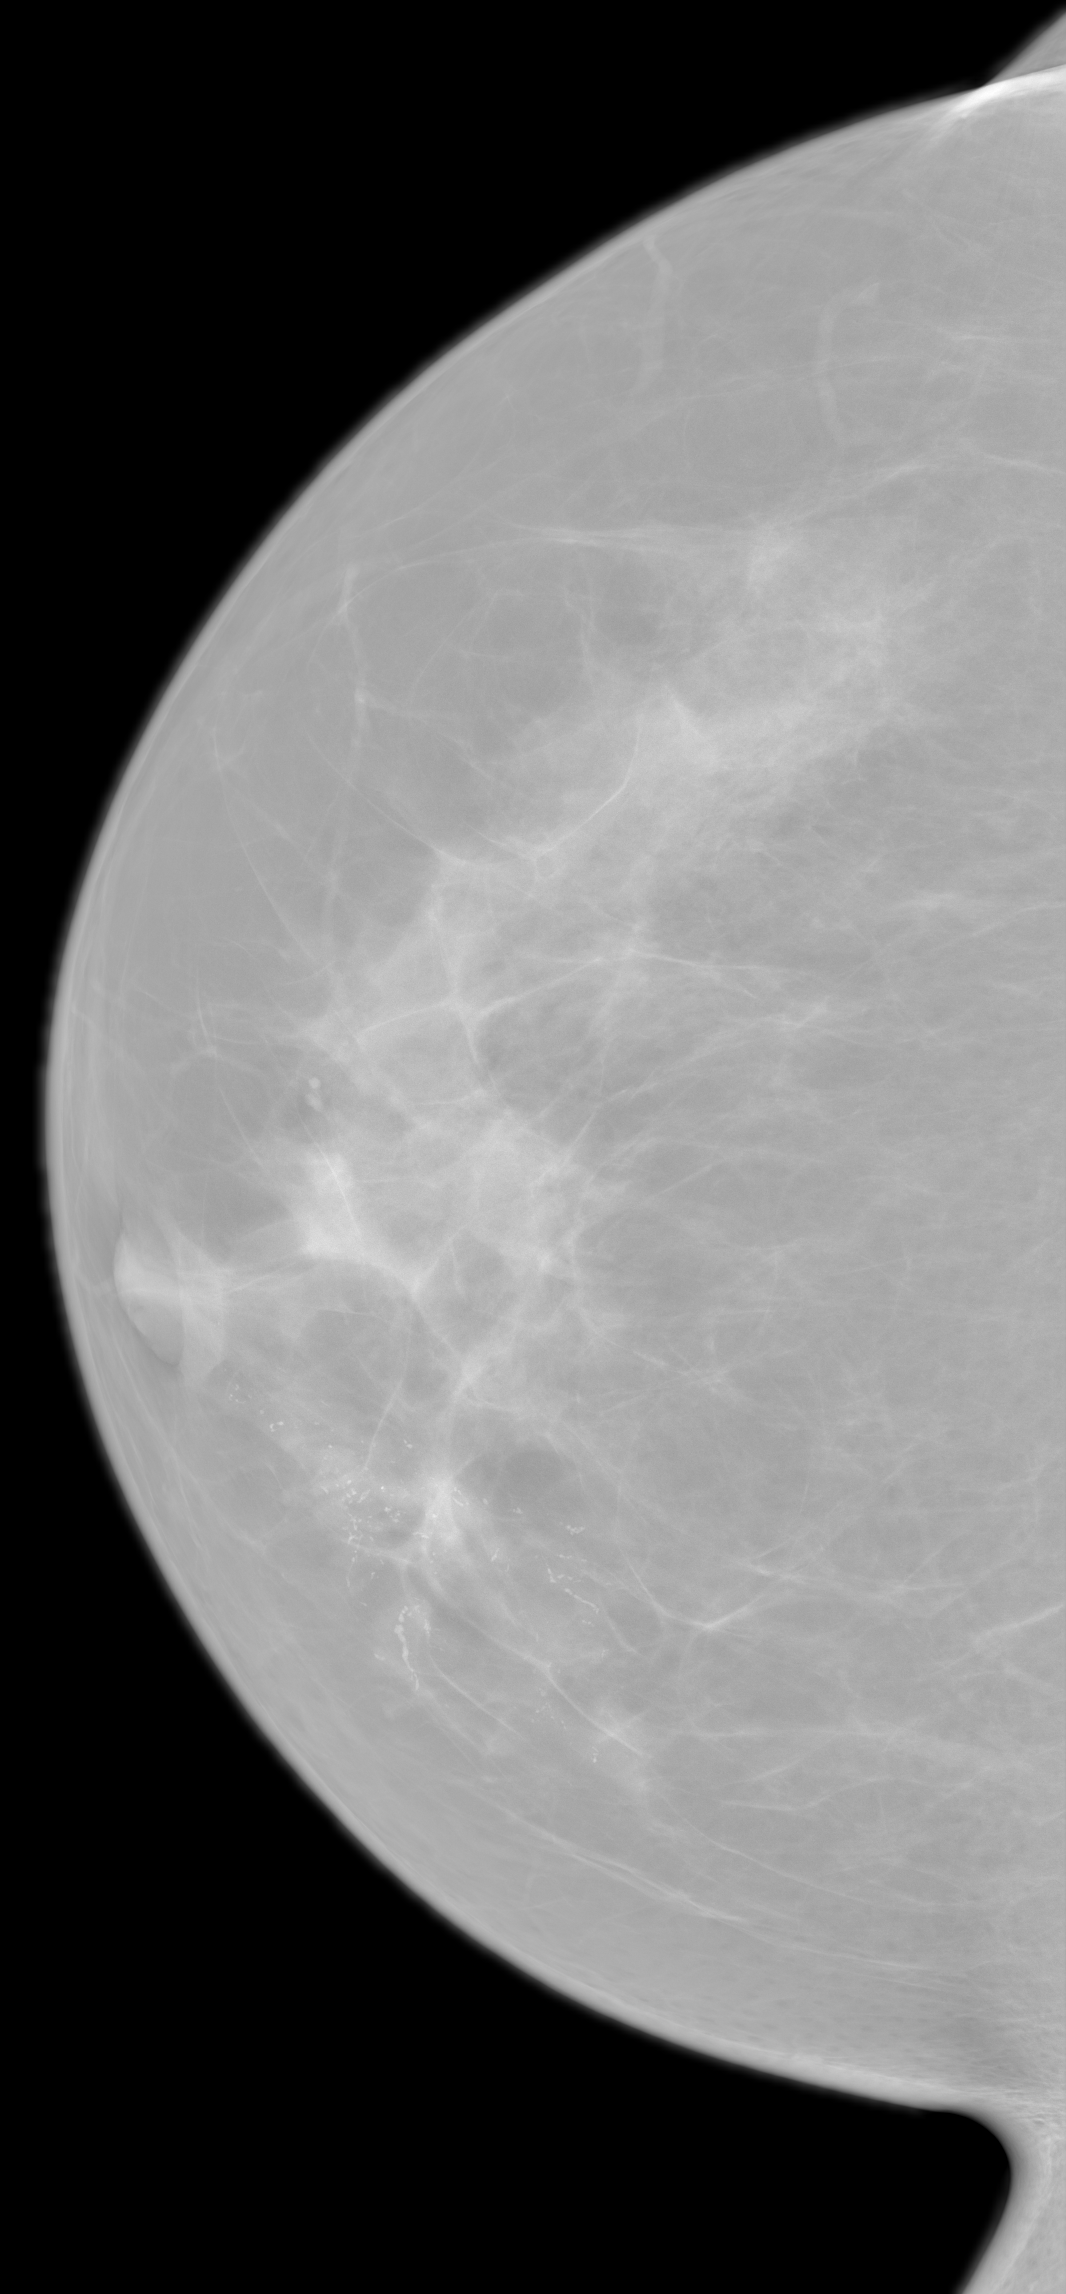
Mammogram of the right breast, craniocaudal (CC) view.
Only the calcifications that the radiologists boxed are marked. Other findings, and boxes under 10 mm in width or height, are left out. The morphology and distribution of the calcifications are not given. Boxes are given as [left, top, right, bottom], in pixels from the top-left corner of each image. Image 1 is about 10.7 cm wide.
The radiologists marked microcalcifications in image 1: [197, 1366, 673, 1786].
The box measures about 48 x 42 mm (width x height).
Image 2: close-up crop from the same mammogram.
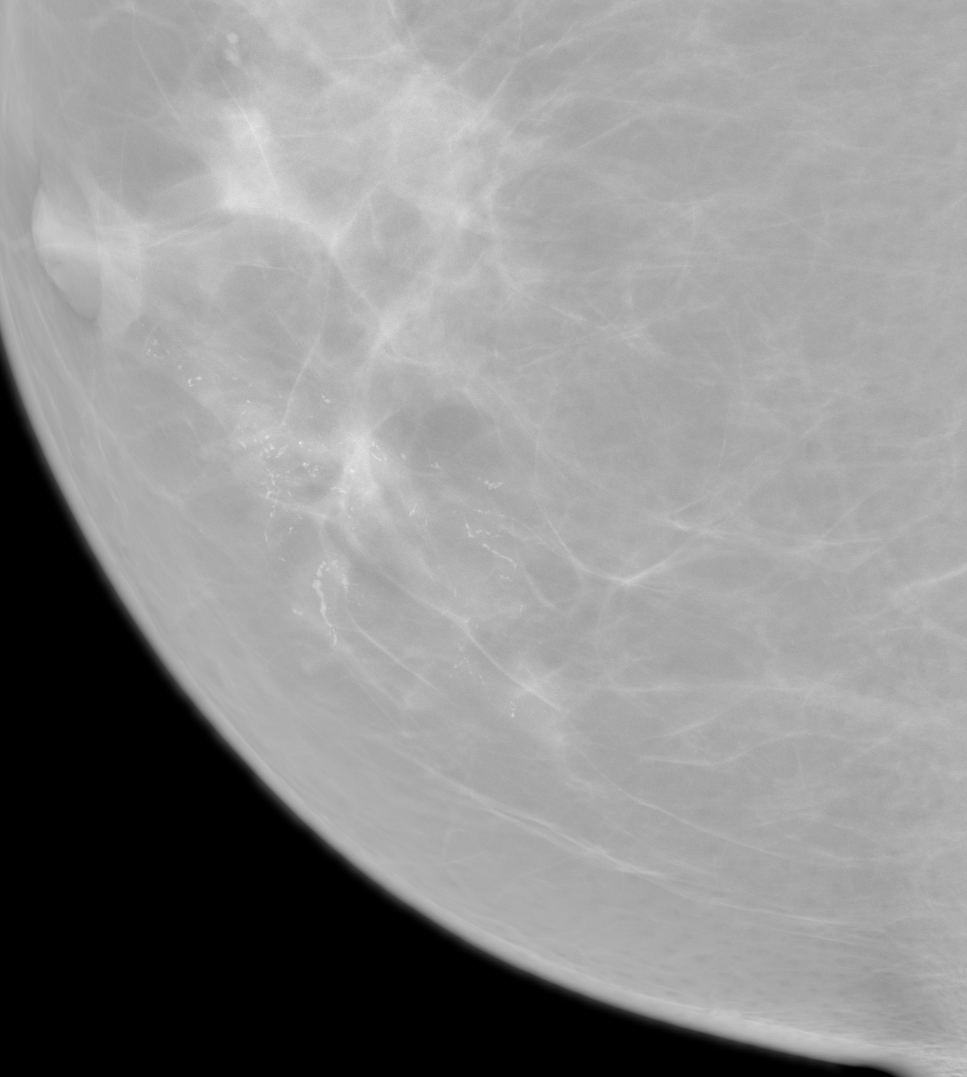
Microcalcifications are marked in image 2 (one box): [115, 321, 591, 741].